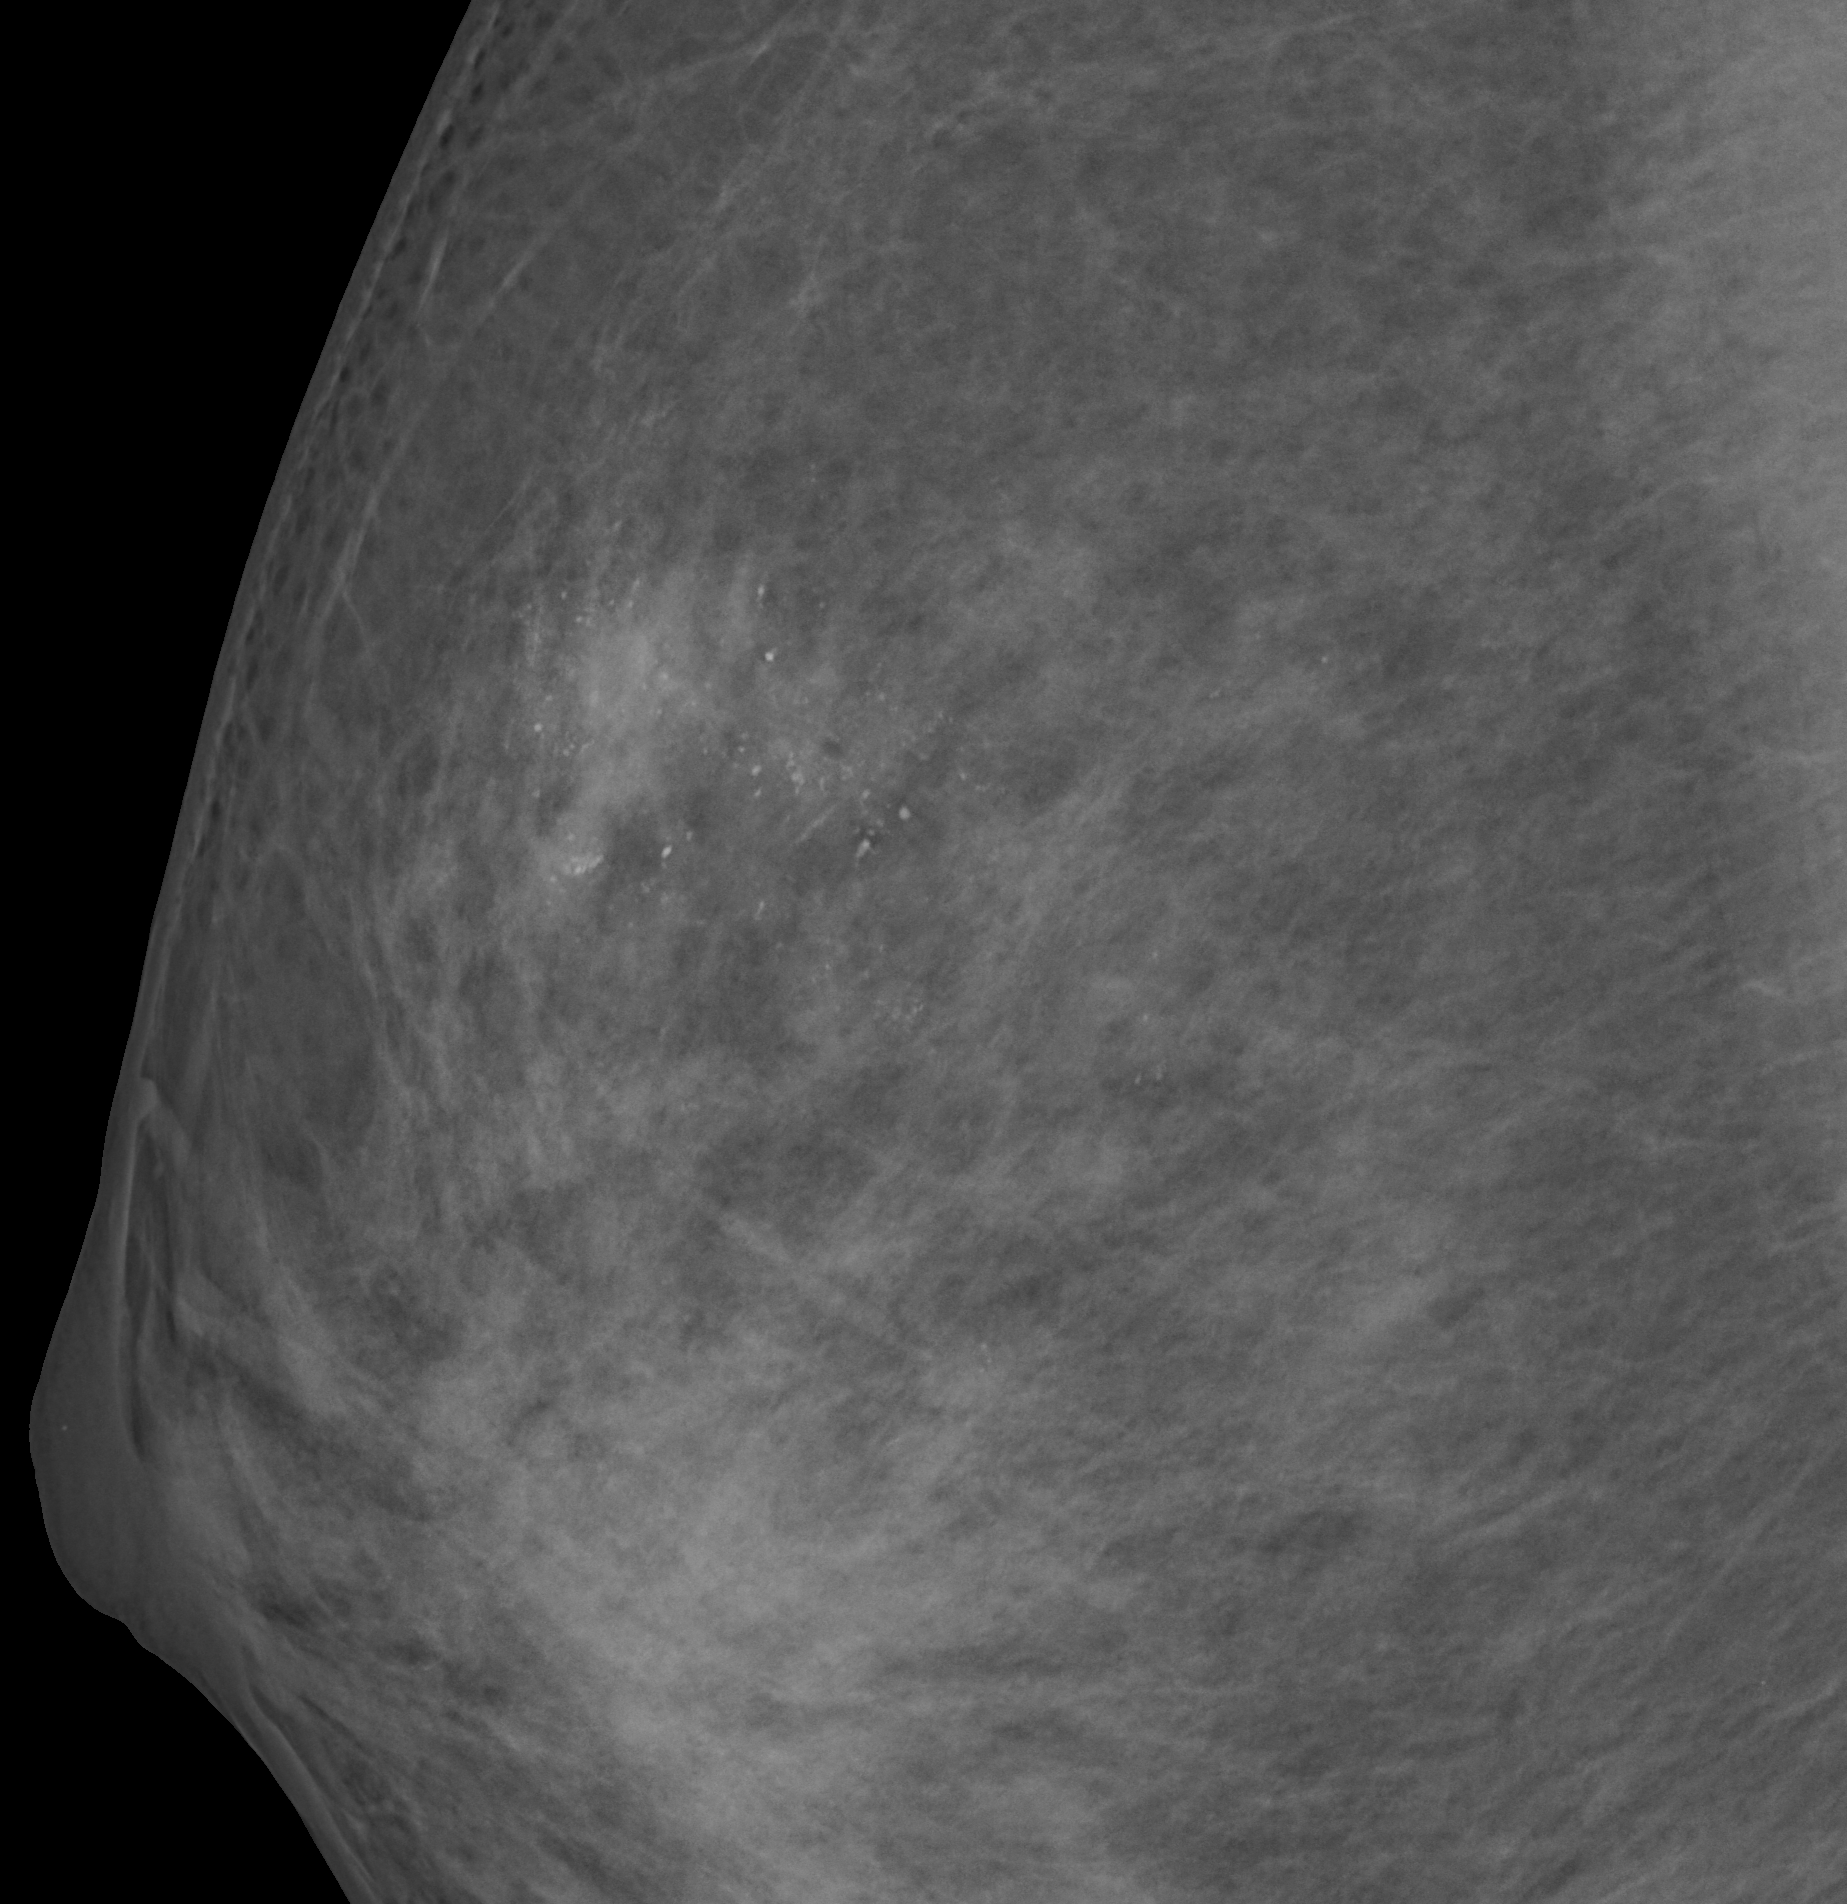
Part of a mammogram, cropped from the full view.
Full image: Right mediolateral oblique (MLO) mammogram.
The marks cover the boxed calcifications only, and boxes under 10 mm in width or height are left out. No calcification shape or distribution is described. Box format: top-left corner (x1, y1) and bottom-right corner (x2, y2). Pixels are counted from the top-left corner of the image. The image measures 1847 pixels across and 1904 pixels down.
Marked: microcalcifications, at {"x1": 493, "y1": 560, "x2": 1134, "y2": 1343}.